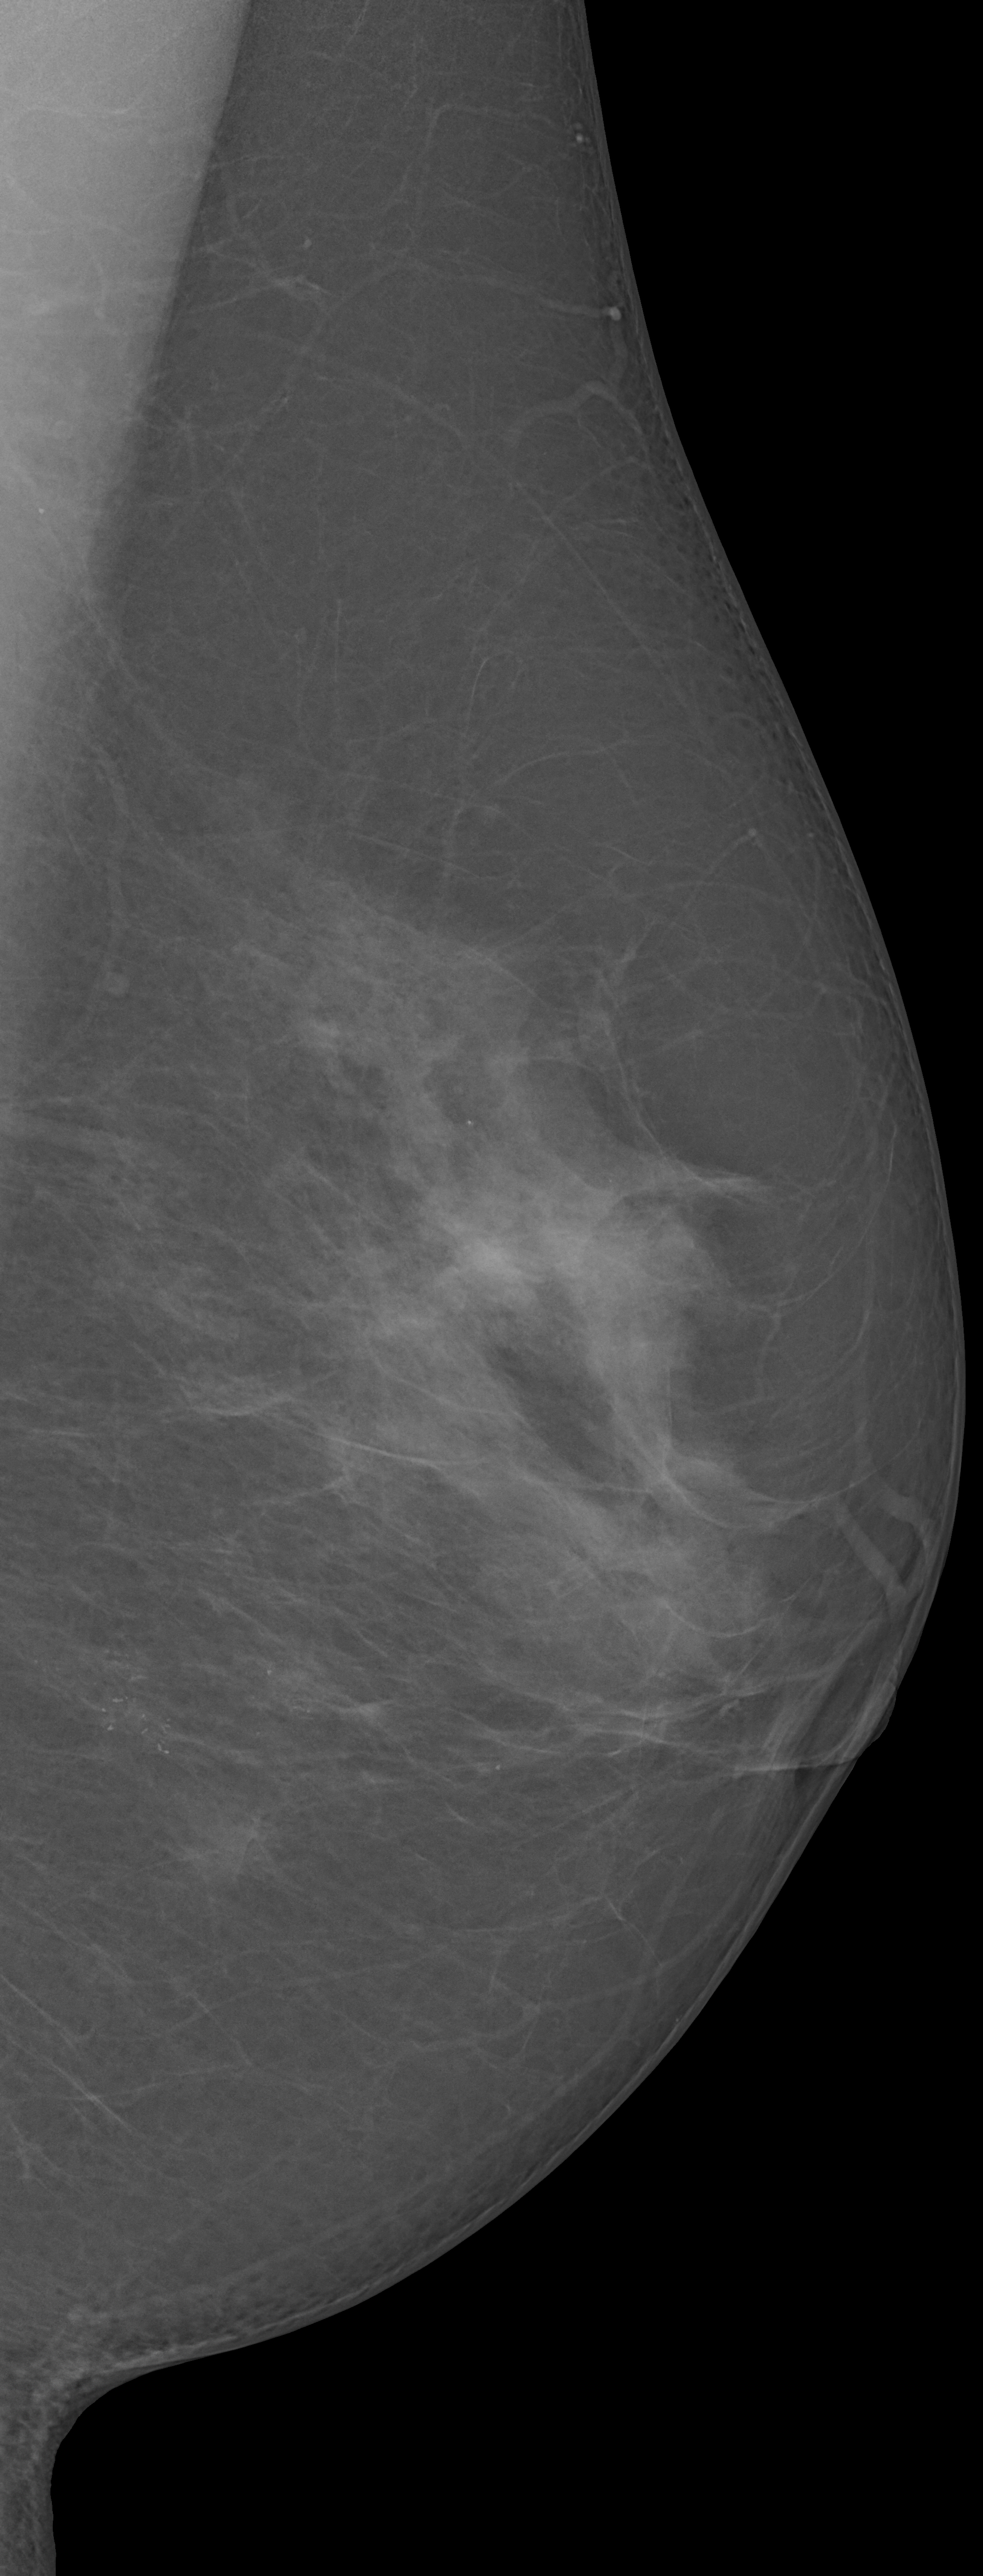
Mammogram of the left breast, MLO view.
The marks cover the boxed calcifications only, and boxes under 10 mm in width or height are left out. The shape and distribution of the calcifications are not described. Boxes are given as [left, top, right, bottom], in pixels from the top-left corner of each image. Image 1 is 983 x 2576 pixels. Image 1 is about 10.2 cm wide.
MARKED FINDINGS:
The radiologists marked calcifications in image 1: [21, 1637, 353, 1778].
The box measures about 35 x 15 mm (width x height).
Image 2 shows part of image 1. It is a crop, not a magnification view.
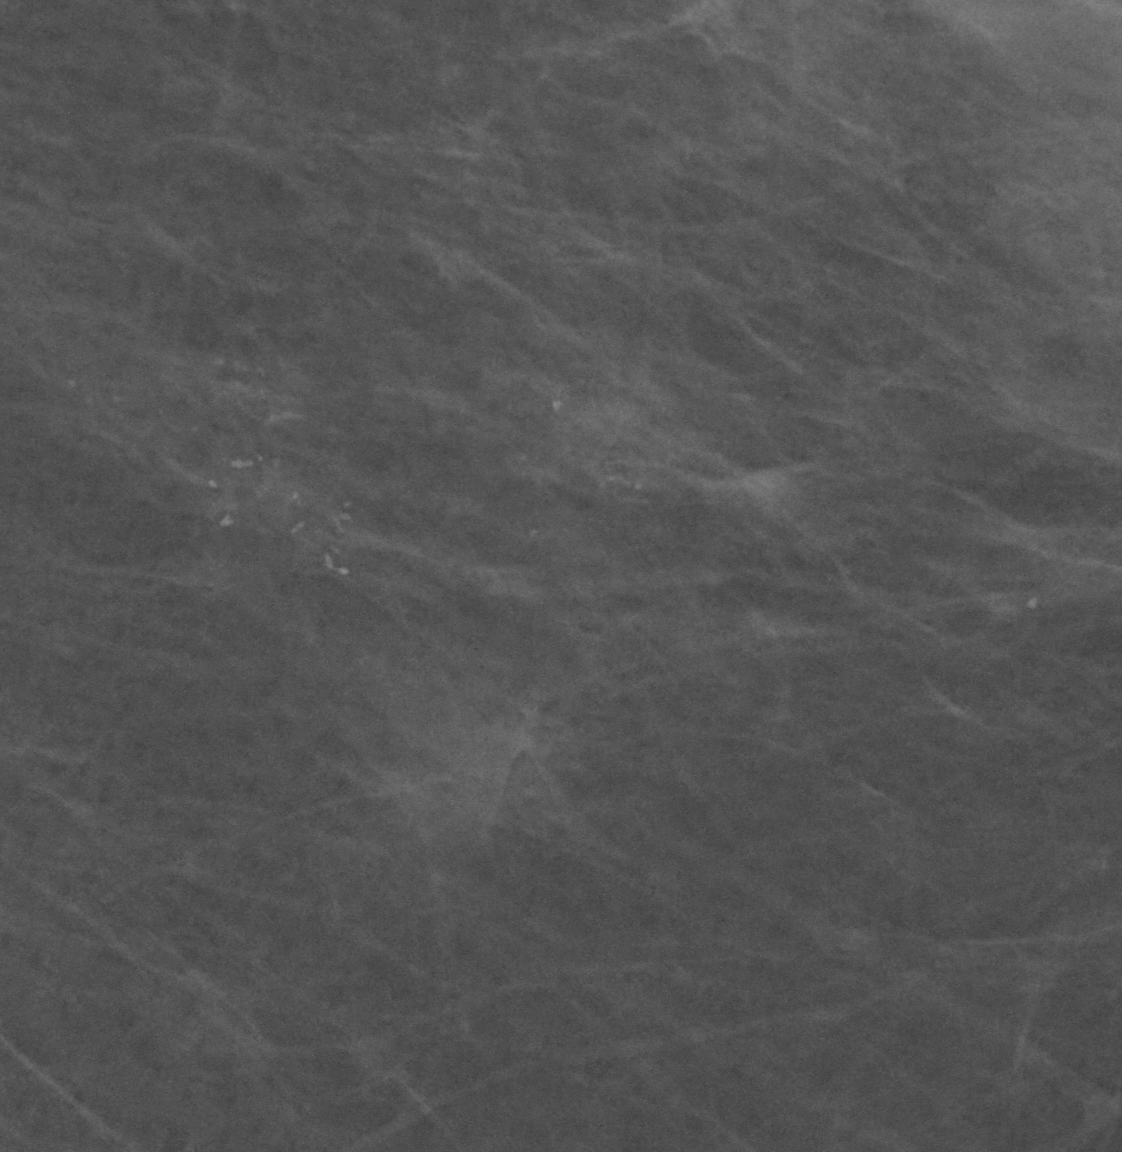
Calcifications are marked in image 2 (one box): [40, 333, 731, 625].